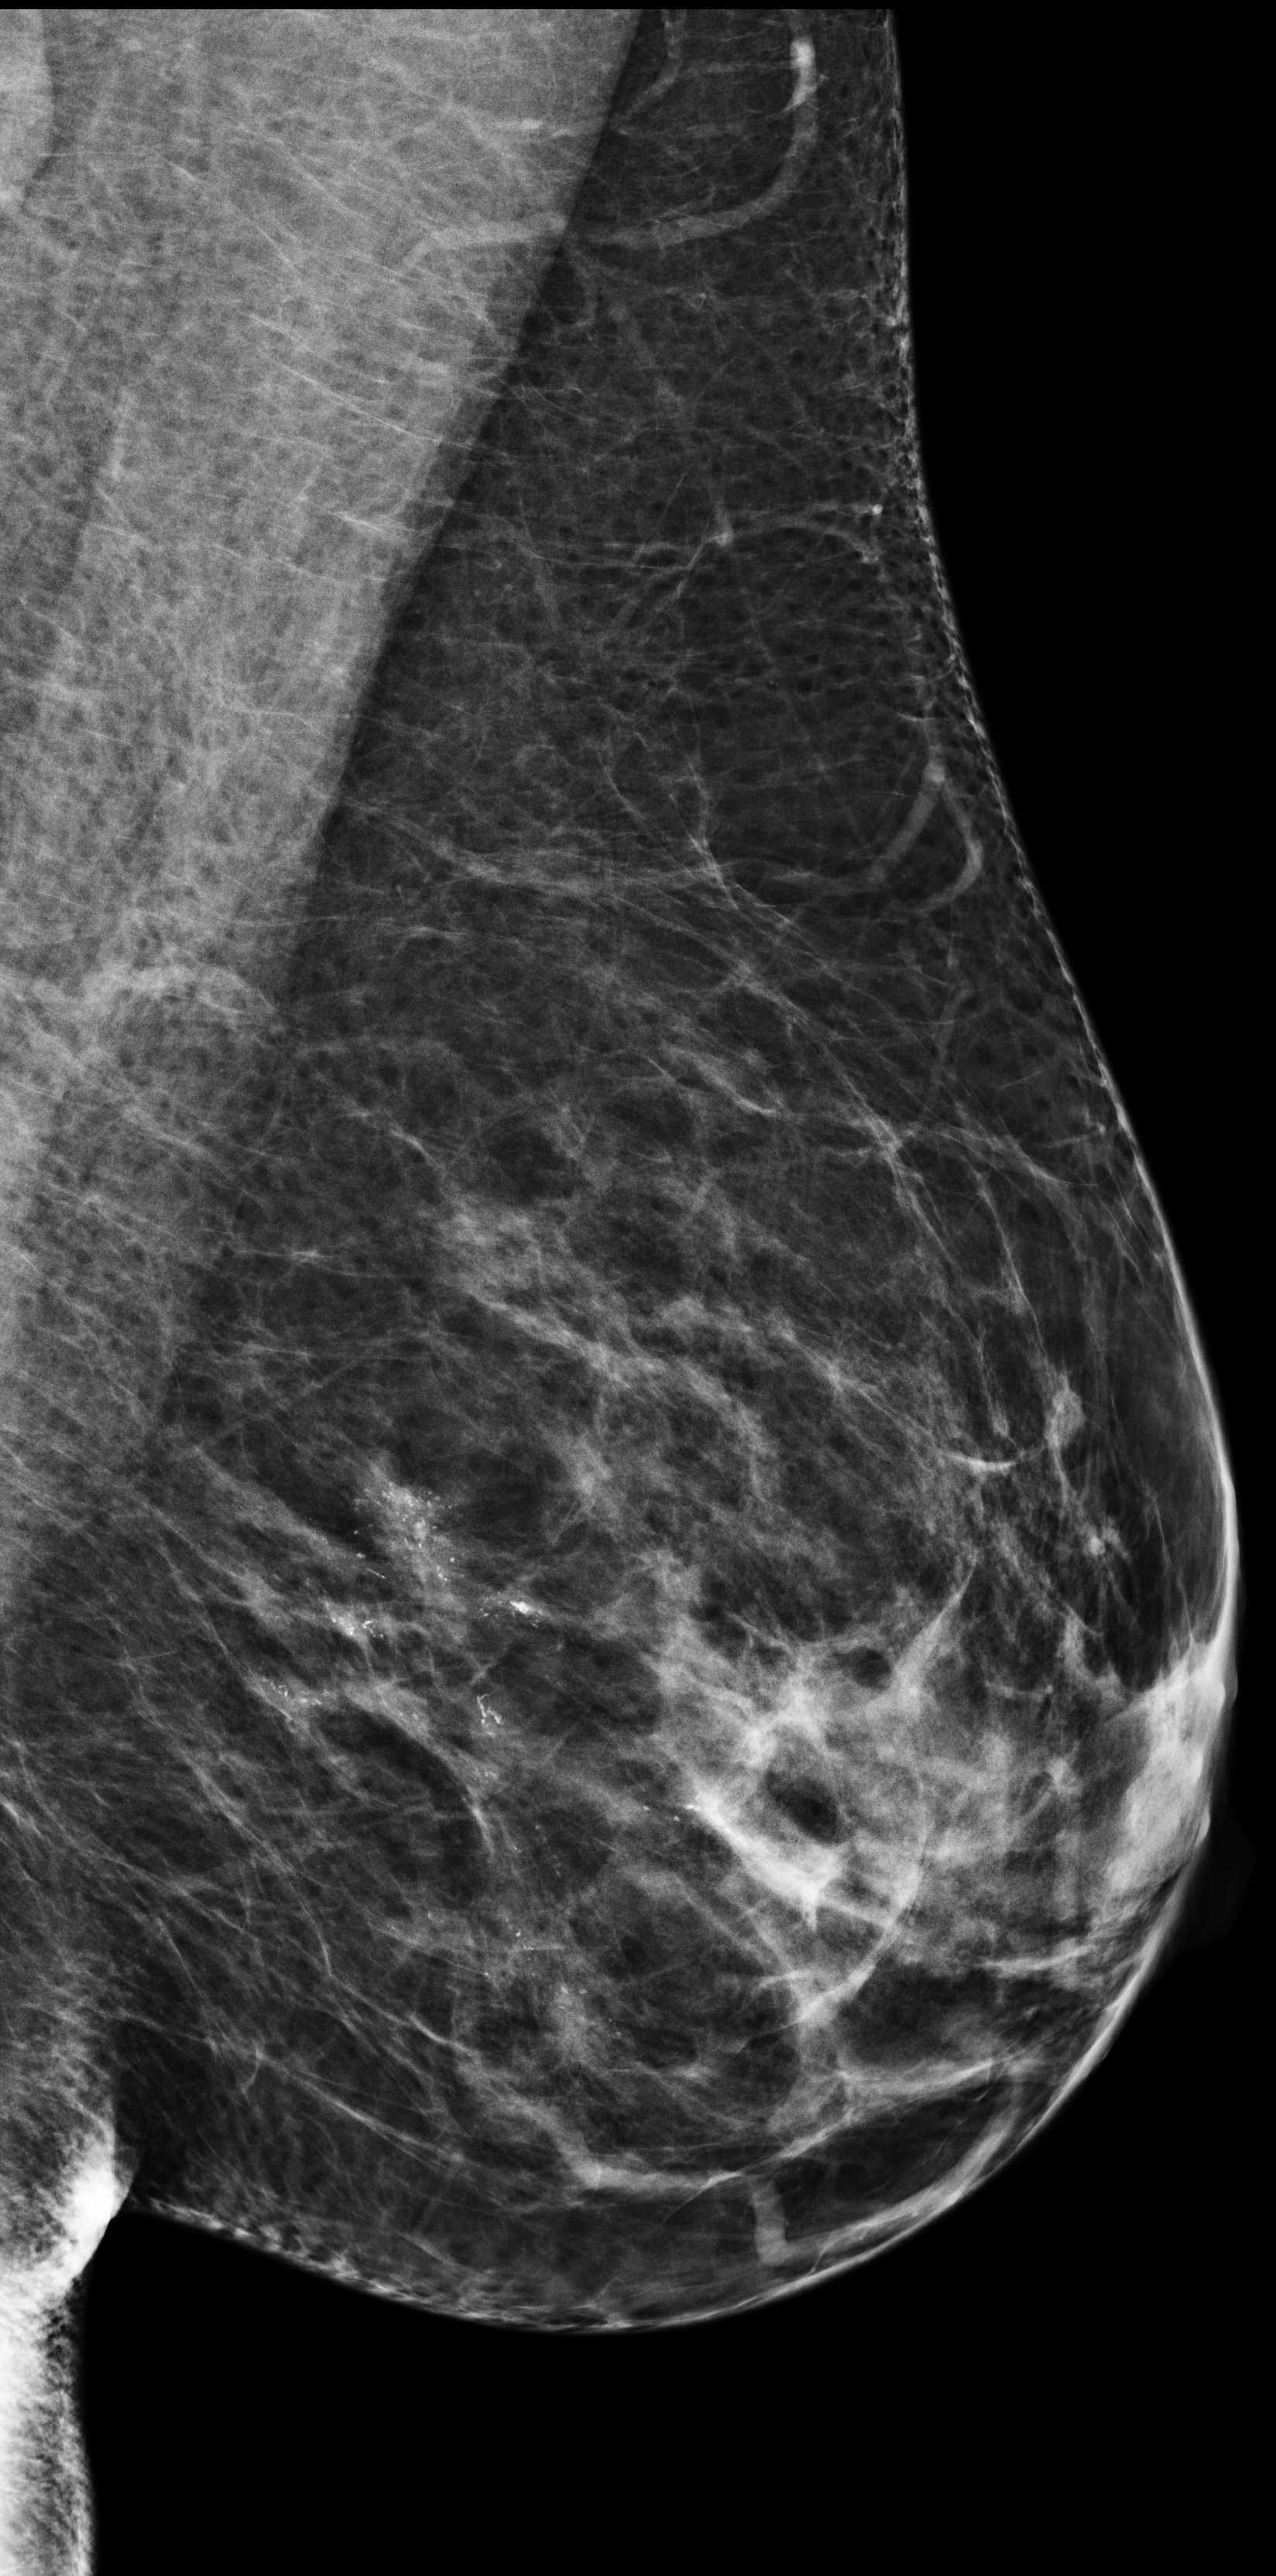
This is the mediolateral oblique (MLO) view of the left breast.
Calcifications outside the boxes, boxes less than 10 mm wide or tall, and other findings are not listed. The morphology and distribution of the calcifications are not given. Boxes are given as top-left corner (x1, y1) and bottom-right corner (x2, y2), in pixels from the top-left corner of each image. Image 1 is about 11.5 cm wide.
Marked calcifications in image 1: (x1=286, y1=1452, x2=544, y2=1804)
Box size (width x height): about 23 x 32 mm
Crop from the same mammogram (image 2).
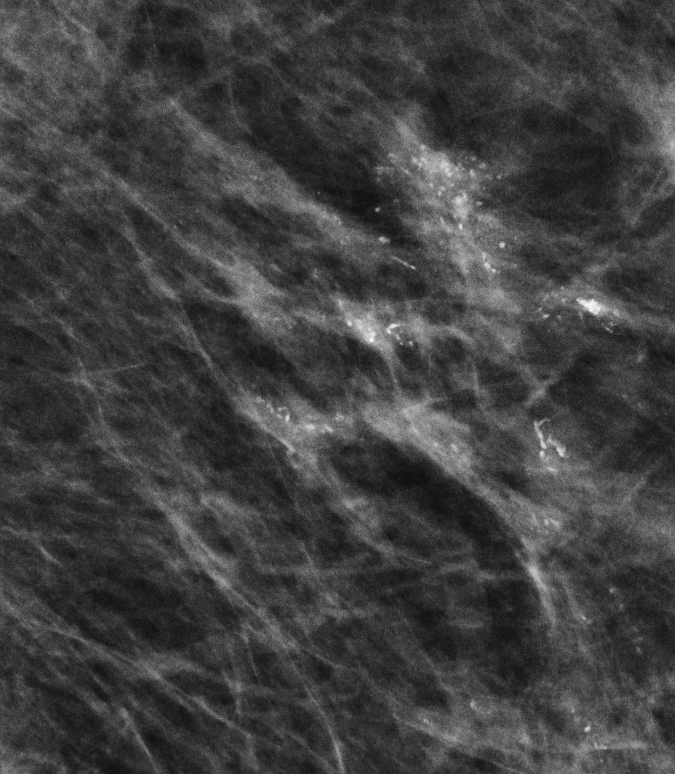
Marked calcifications in image 2: (x1=287, y1=106, x2=621, y2=560)